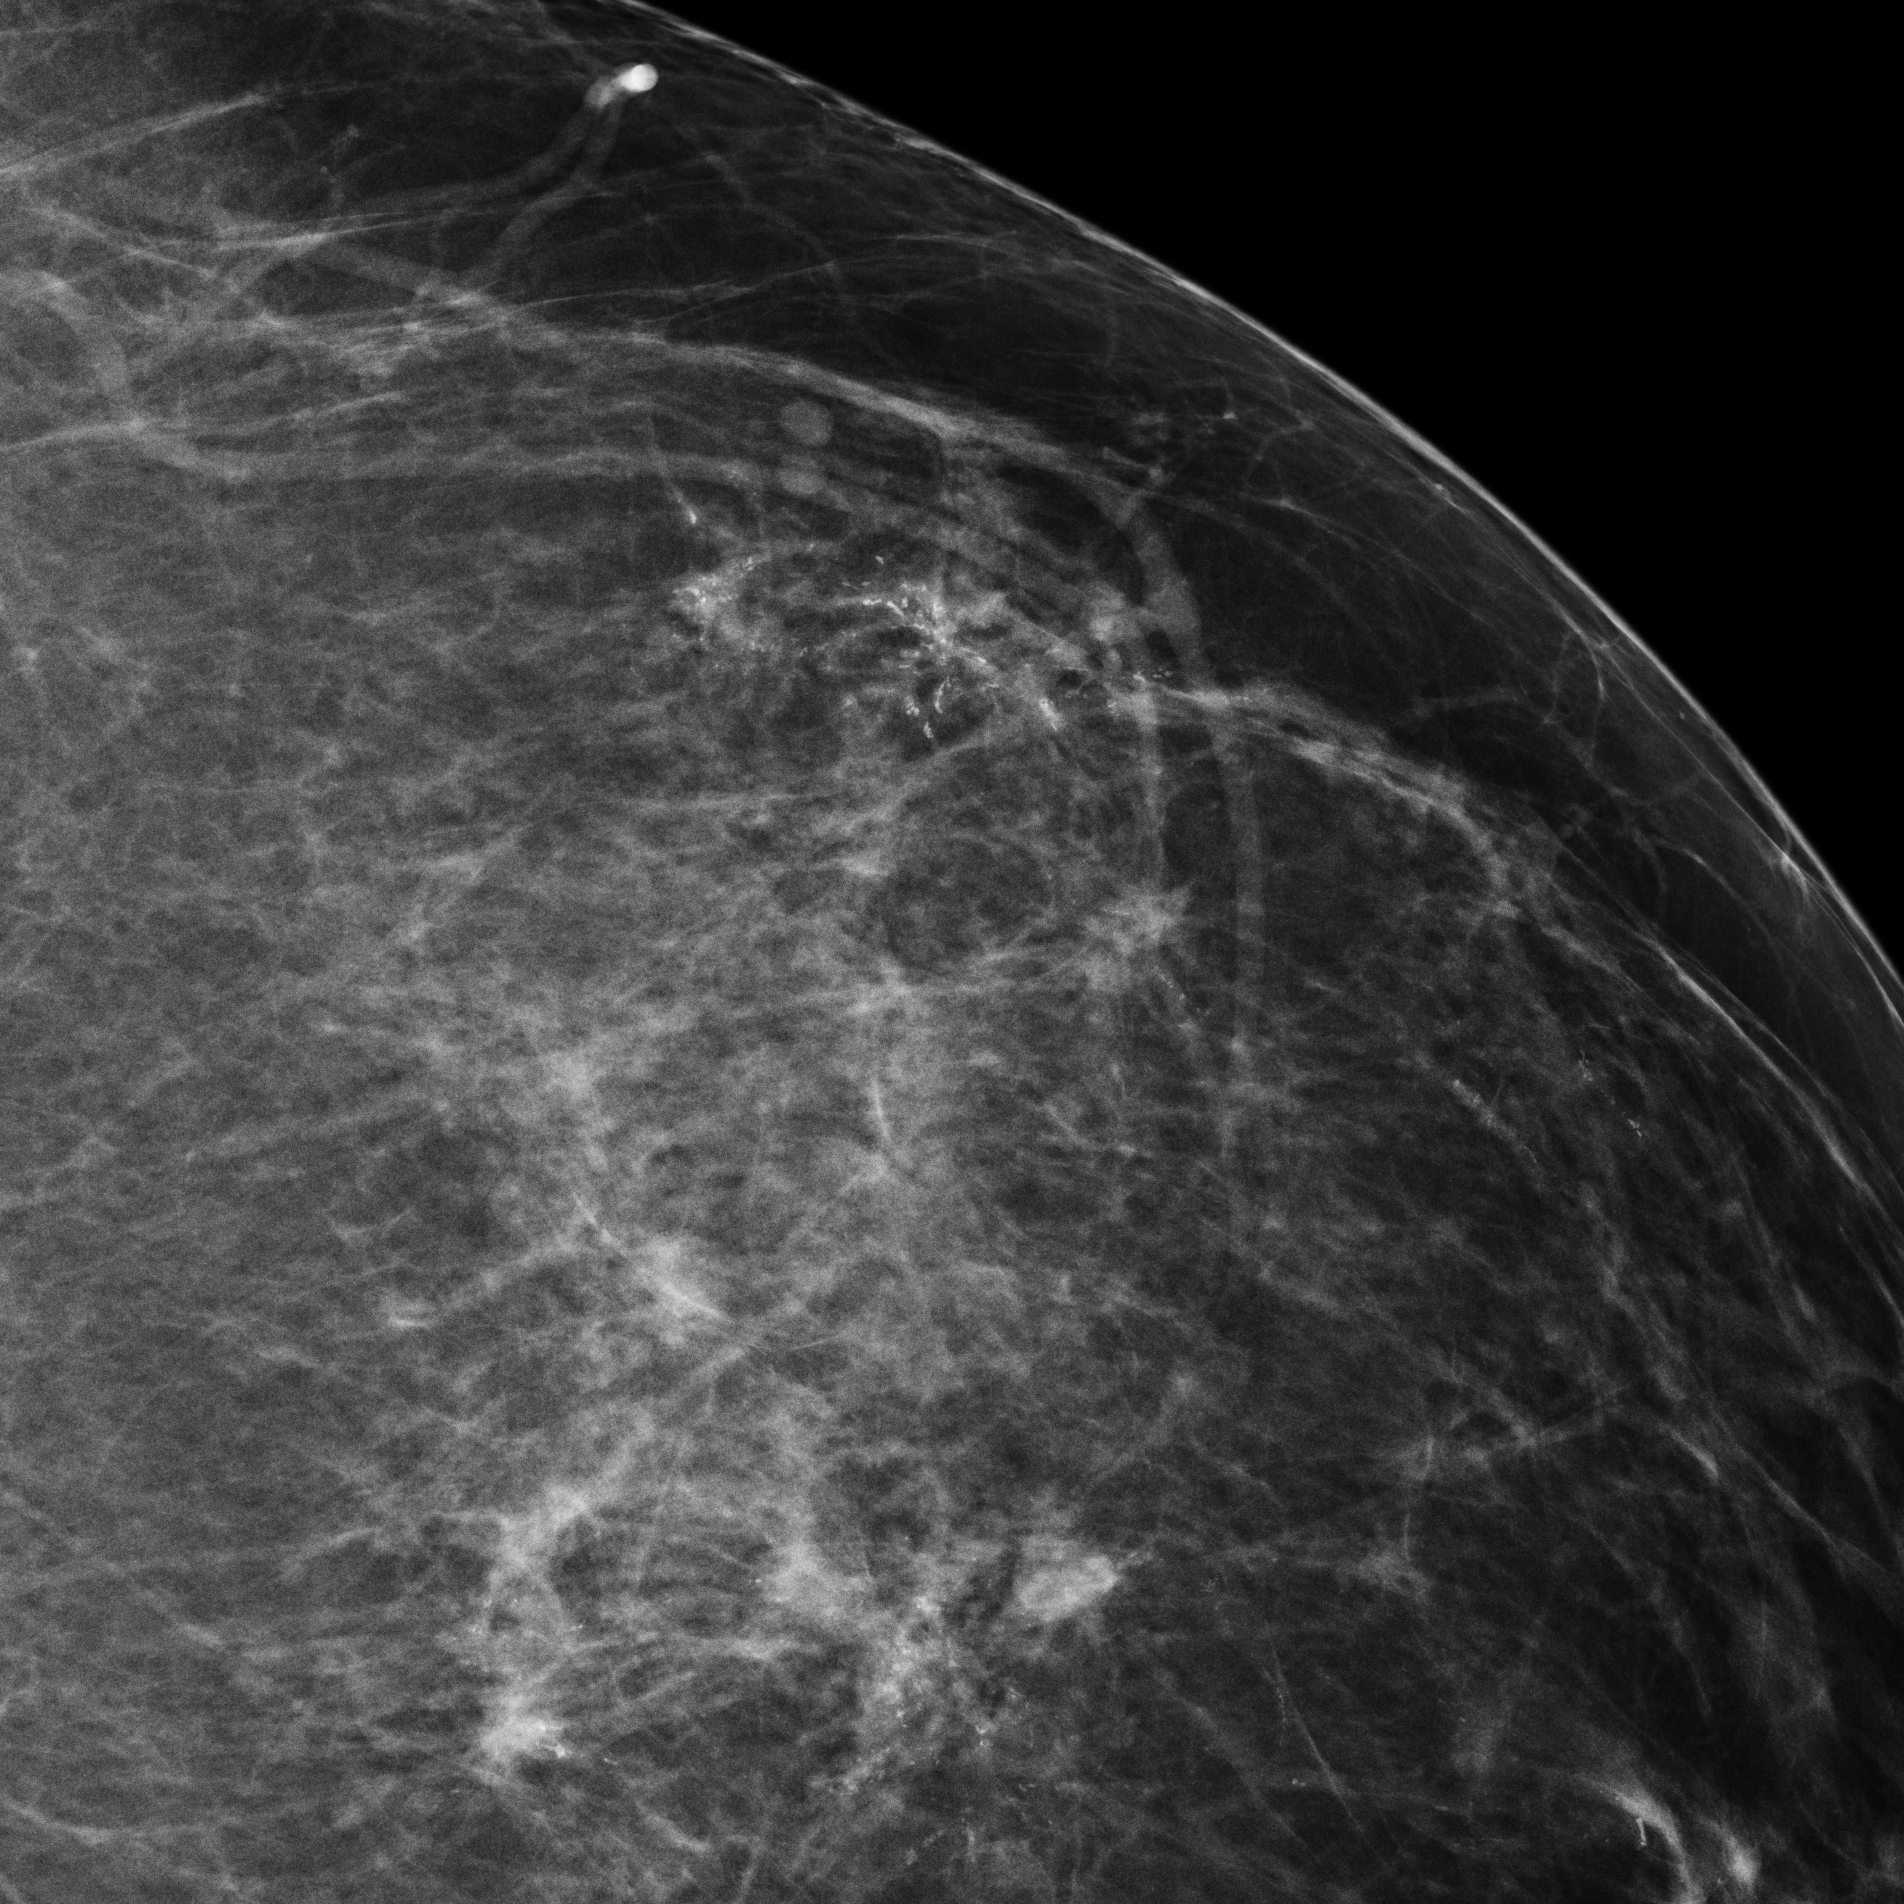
Cropped detail of a digital mammogram.
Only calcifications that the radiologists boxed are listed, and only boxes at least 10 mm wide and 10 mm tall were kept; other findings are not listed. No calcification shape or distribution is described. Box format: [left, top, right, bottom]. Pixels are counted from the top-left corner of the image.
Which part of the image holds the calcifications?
Marked: microcalcifications, at [523, 1379, 1147, 1798] and [634, 454, 1326, 798].